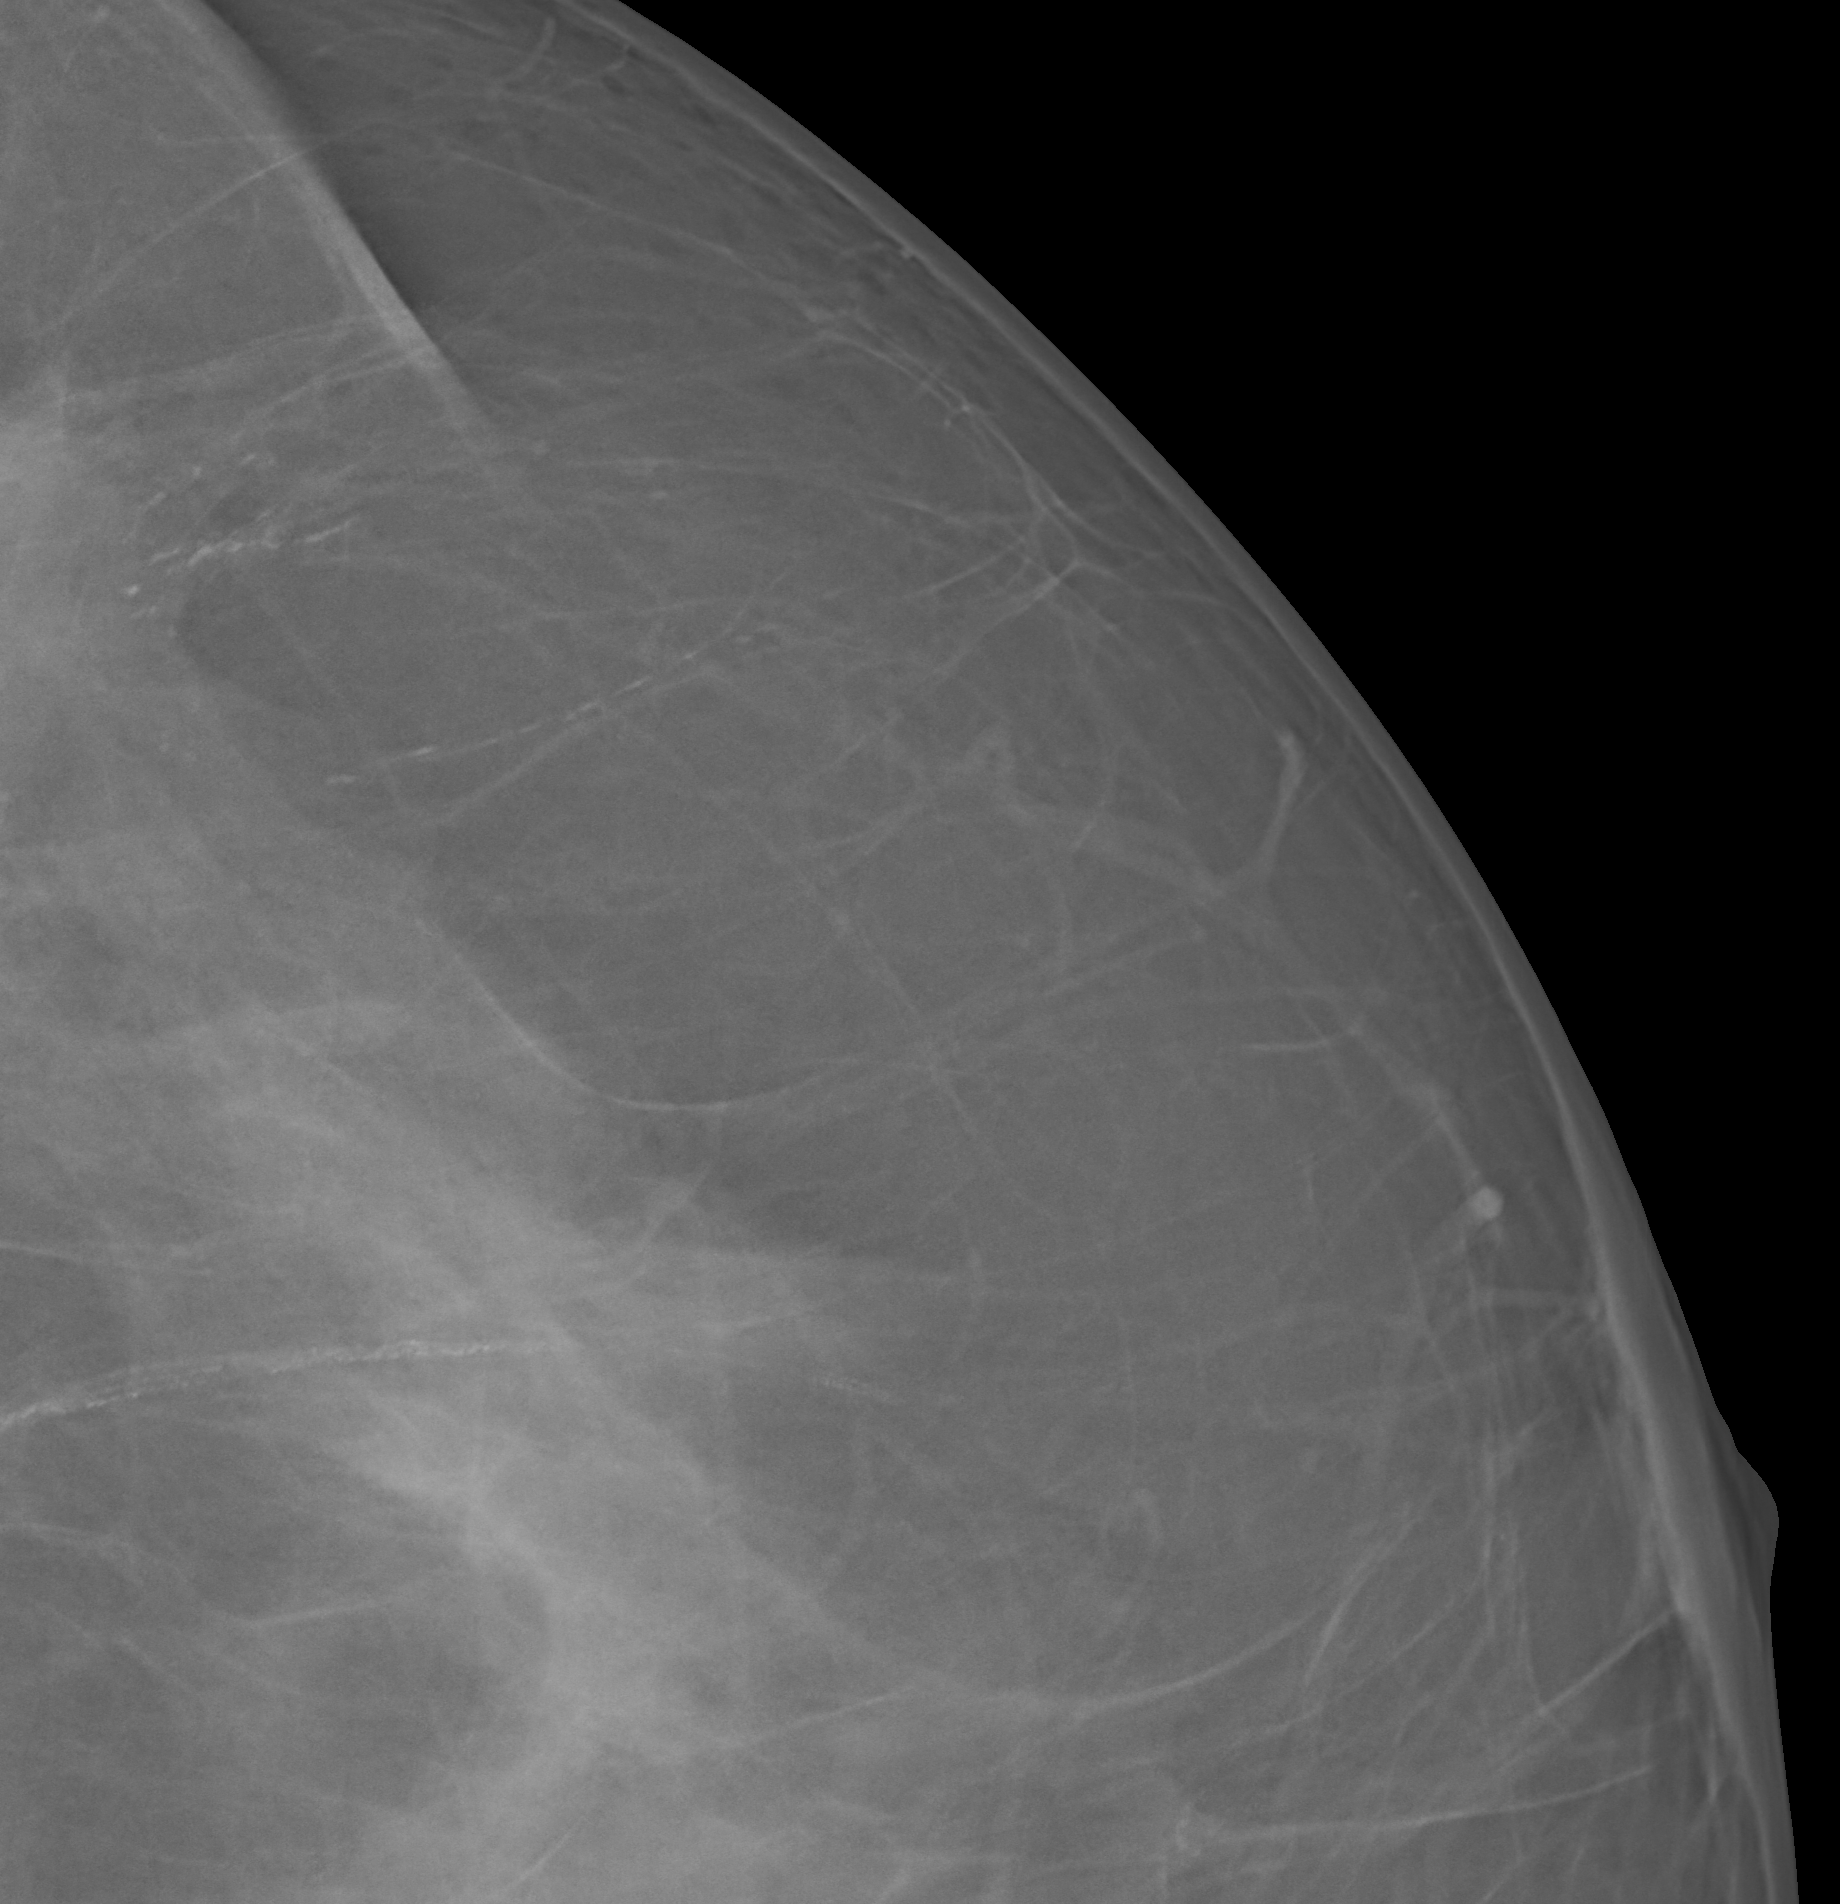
This image is cropped from a mammogram.
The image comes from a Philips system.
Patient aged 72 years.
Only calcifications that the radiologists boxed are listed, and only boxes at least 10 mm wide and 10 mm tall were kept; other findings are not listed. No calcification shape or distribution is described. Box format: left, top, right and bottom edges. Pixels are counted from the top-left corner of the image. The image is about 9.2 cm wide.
The radiologists marked calcifications: (left=94, top=388, right=775, bottom=830).
Size of the box: about 34 x 22 mm (width x height).